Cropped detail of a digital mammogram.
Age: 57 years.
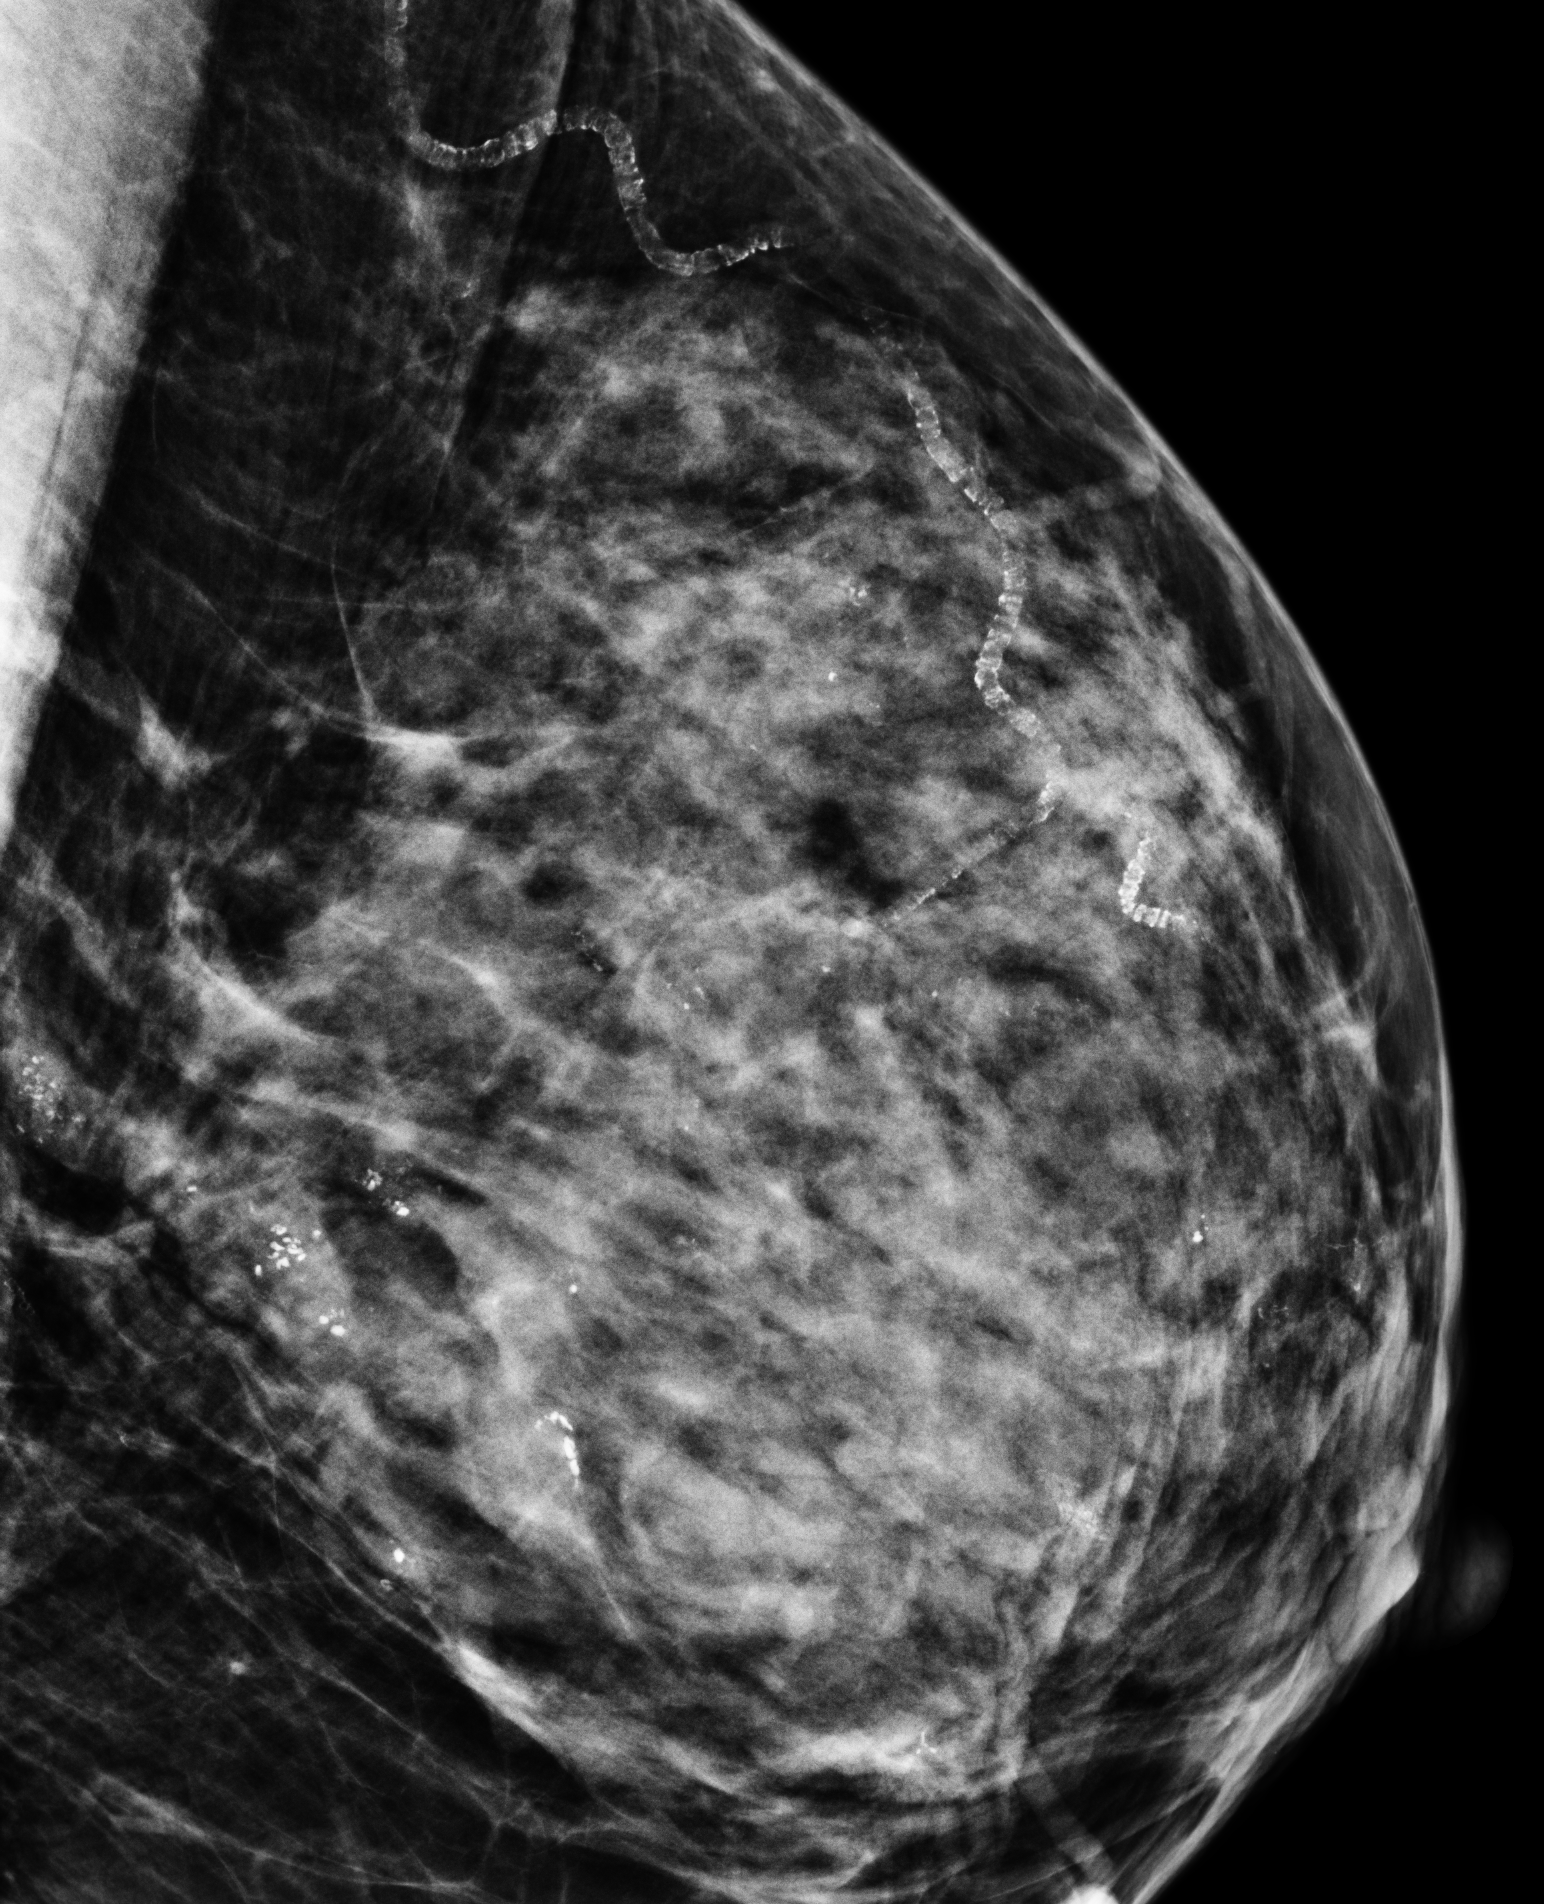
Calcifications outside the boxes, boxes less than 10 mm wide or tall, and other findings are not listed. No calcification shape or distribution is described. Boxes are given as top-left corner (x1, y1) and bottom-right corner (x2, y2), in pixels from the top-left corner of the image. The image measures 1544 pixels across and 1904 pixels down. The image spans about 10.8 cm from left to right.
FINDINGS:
Marked: microcalcifications, at (x1=0, y1=917, x2=638, y2=1563) and (x1=1168, y1=1165, x2=1429, y2=1427).
The boxes measure about 45 x 45 mm and 18 x 18 mm (width x height).